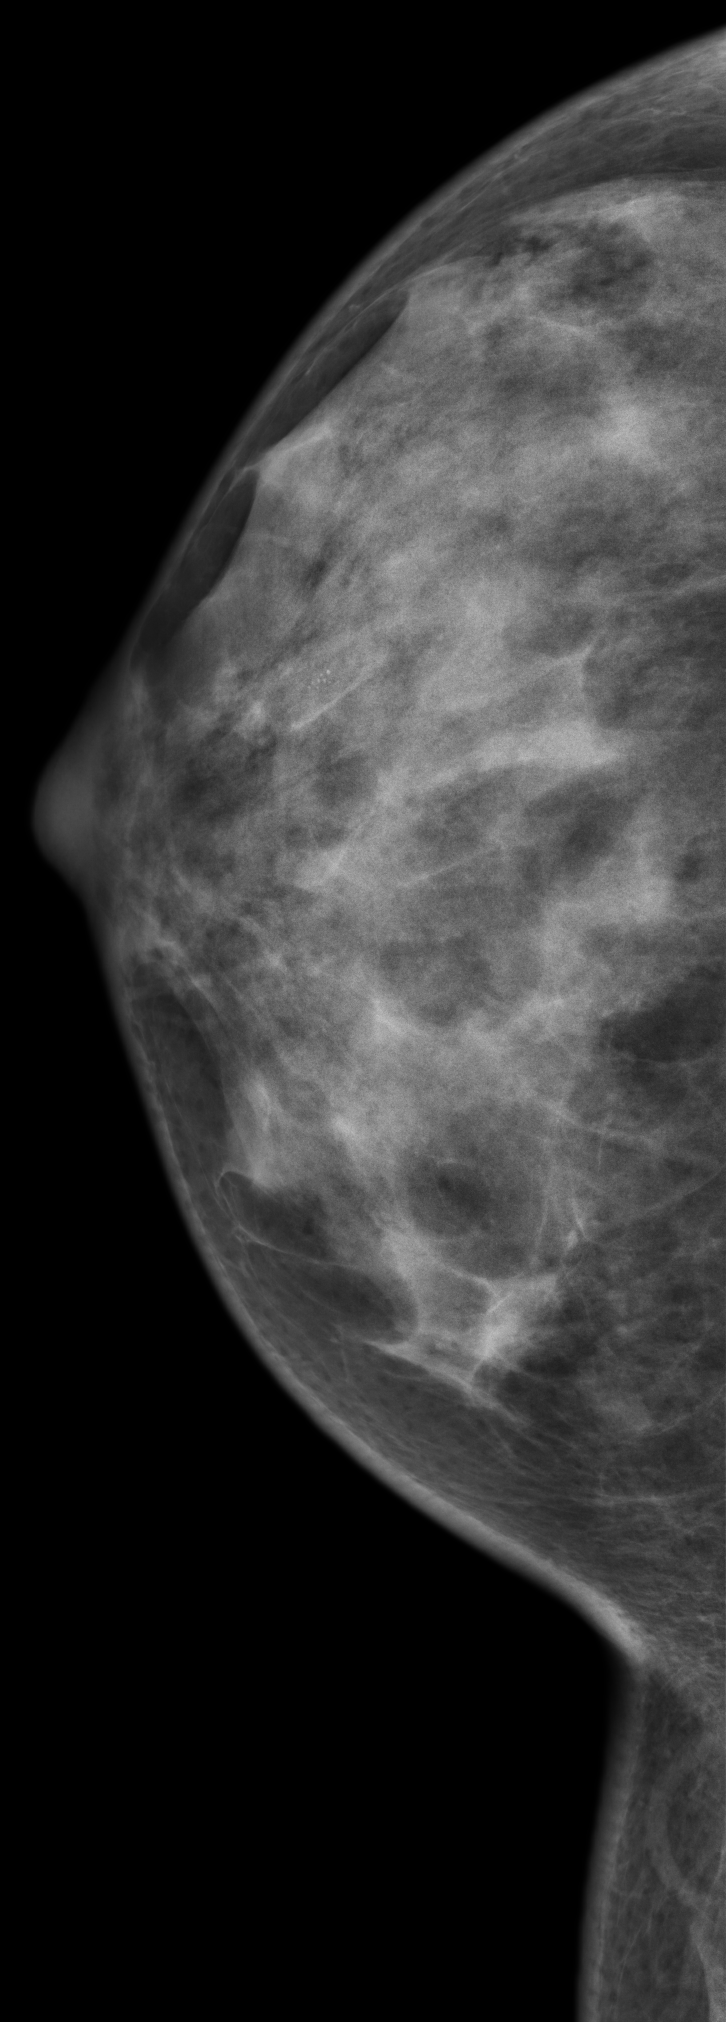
Right CC mammogram.
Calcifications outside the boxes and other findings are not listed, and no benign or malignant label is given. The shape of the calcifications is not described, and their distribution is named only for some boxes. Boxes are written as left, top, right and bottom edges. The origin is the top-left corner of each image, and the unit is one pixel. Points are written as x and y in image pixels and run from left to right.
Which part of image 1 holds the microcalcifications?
The radiologists marked microcalcifications in image 1: (left=266, top=636, right=367, bottom=709).
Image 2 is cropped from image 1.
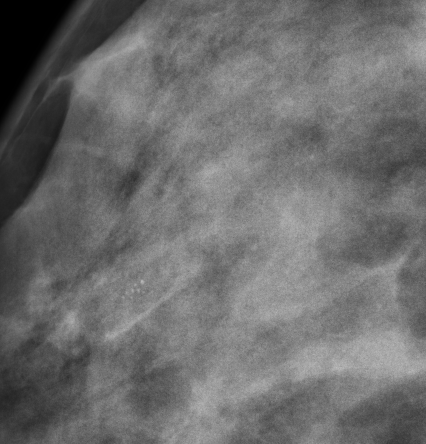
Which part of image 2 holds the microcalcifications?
Within this crop (image 2) the box around the marked calcifications lies at (left=80, top=246, right=181, bottom=319).
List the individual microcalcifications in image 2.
The radiologists marked 8 calcifications individually in image 2, at (x=123, y=297), (x=127, y=292), (x=131, y=297), (x=132, y=290), (x=135, y=284), (x=138, y=290), (x=142, y=281), (x=143, y=292).